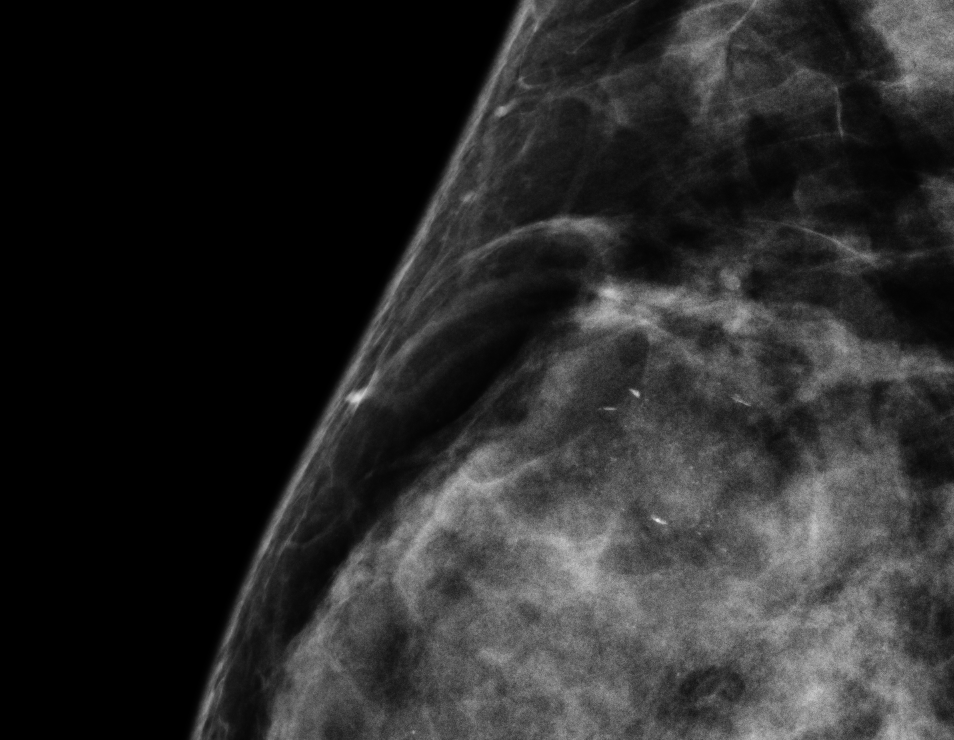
This image is cropped from a mammogram.
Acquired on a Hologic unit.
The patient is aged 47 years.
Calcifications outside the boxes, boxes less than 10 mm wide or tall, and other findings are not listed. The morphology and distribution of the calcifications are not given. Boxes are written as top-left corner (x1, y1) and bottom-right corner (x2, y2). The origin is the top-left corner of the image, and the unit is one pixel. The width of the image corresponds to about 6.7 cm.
In the image, one box marks calcifications, at {"x1": 568, "y1": 341, "x2": 792, "y2": 561}.
Size of the box: about 16 x 15 mm (width x height).